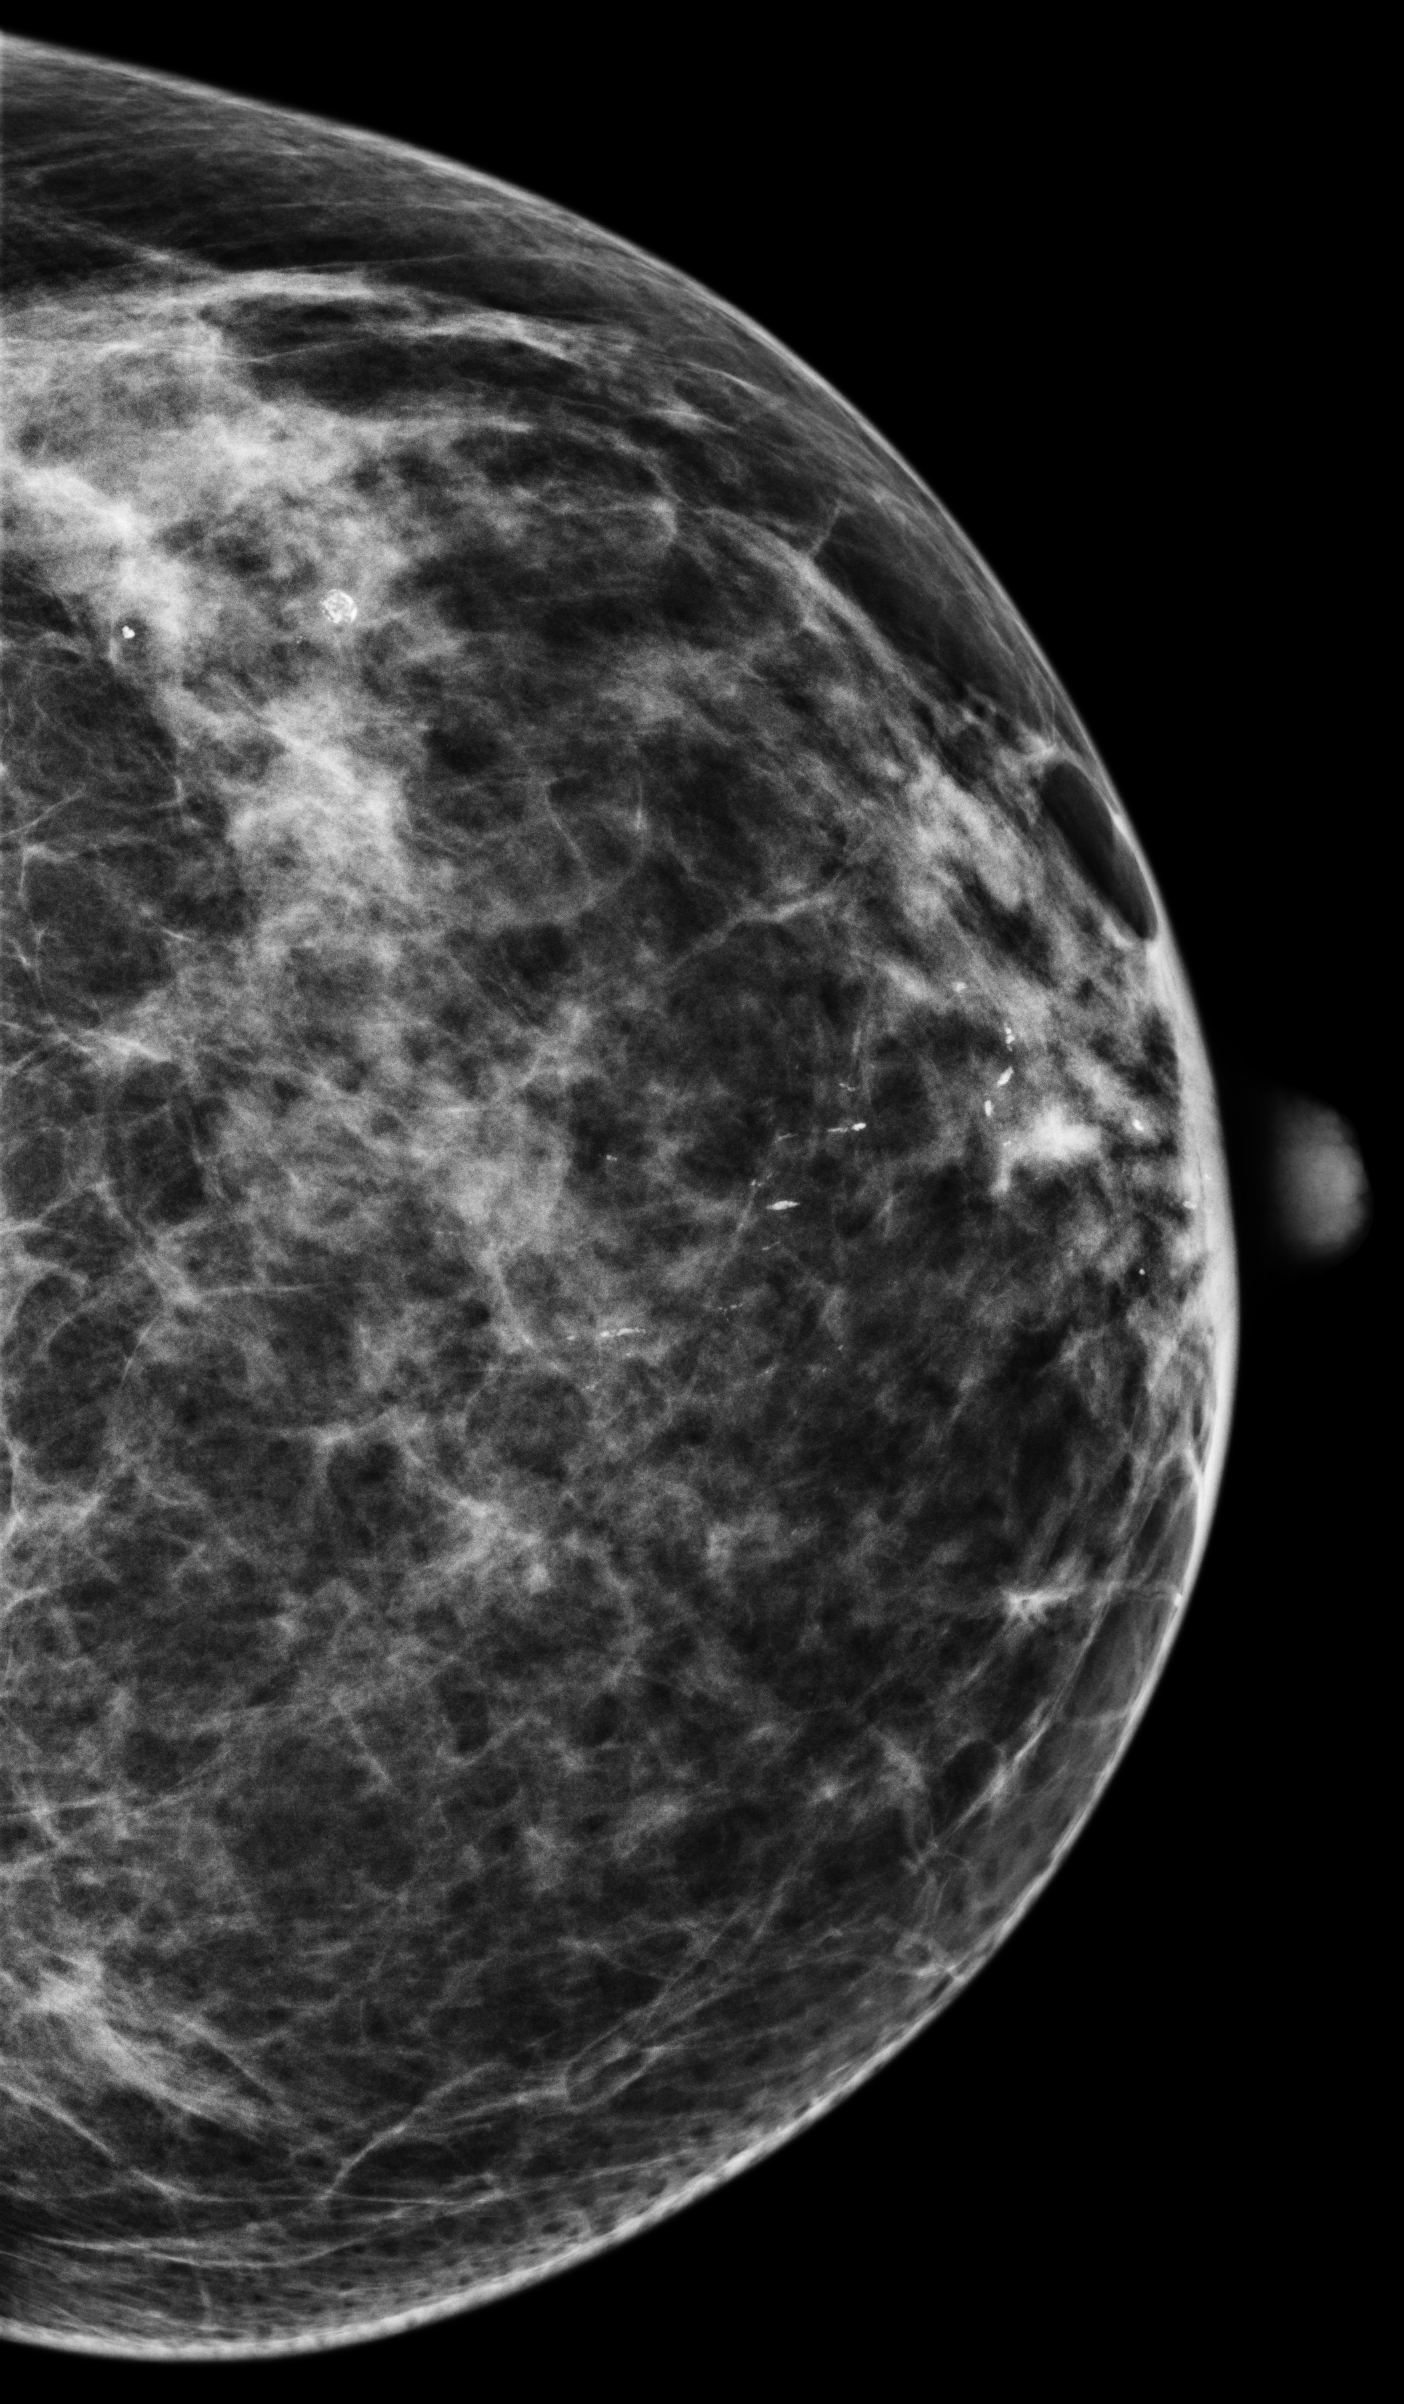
This is the CC view of the left breast.
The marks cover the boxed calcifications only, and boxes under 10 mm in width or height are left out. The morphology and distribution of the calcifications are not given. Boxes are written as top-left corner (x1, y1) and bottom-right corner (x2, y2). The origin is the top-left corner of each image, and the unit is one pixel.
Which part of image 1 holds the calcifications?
The radiologists marked calcifications in image 1: (x1=495, y1=981, x2=1065, y2=1381).
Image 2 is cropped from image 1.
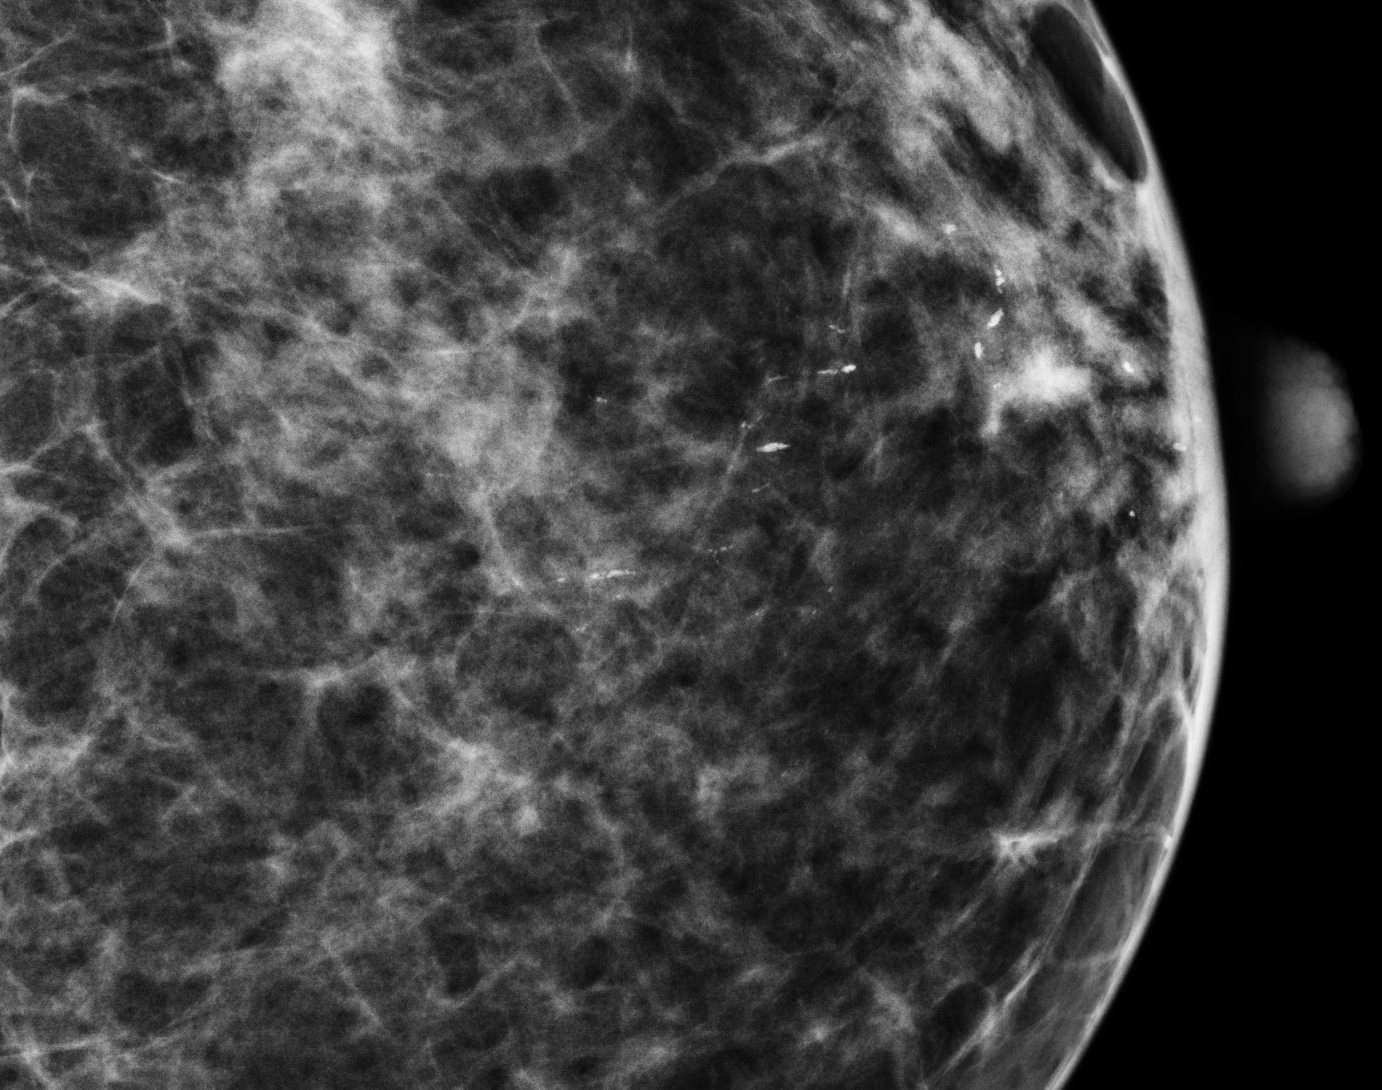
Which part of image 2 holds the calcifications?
Within this crop (image 2) the box around the marked calcifications lies at (x1=485, y1=223, x2=1055, y2=623).